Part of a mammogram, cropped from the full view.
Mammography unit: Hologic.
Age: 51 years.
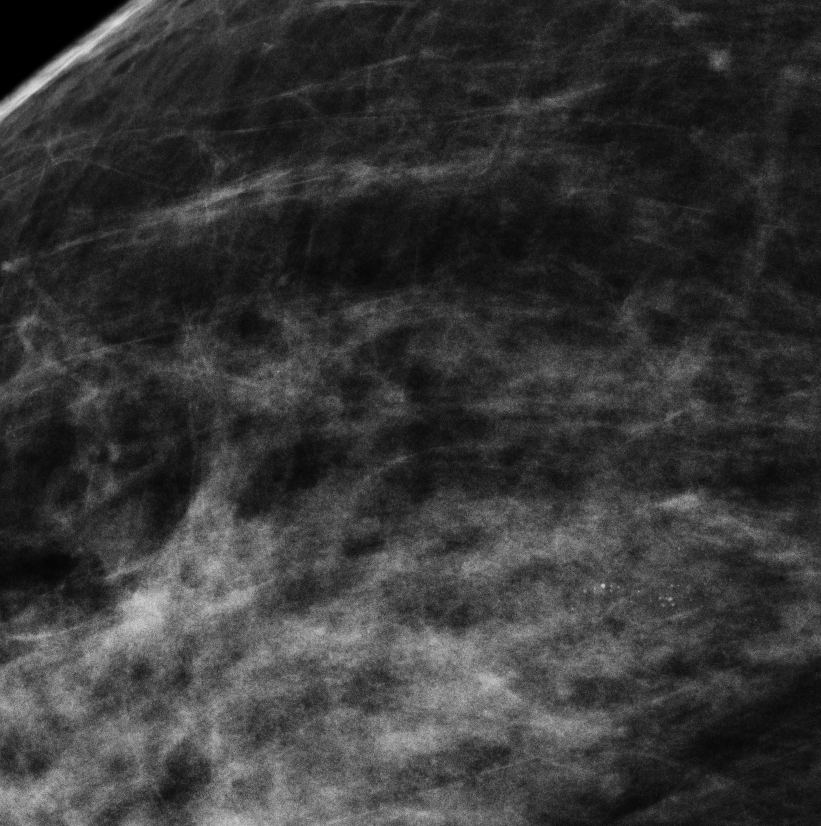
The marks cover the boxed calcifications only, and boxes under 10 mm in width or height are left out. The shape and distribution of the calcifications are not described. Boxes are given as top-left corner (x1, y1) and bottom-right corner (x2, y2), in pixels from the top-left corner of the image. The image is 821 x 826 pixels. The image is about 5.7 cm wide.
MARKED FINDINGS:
Marked: calcifications, at (x1=465, y1=489, x2=772, y2=708).
Size of the box: about 21 x 15 mm (width x height).